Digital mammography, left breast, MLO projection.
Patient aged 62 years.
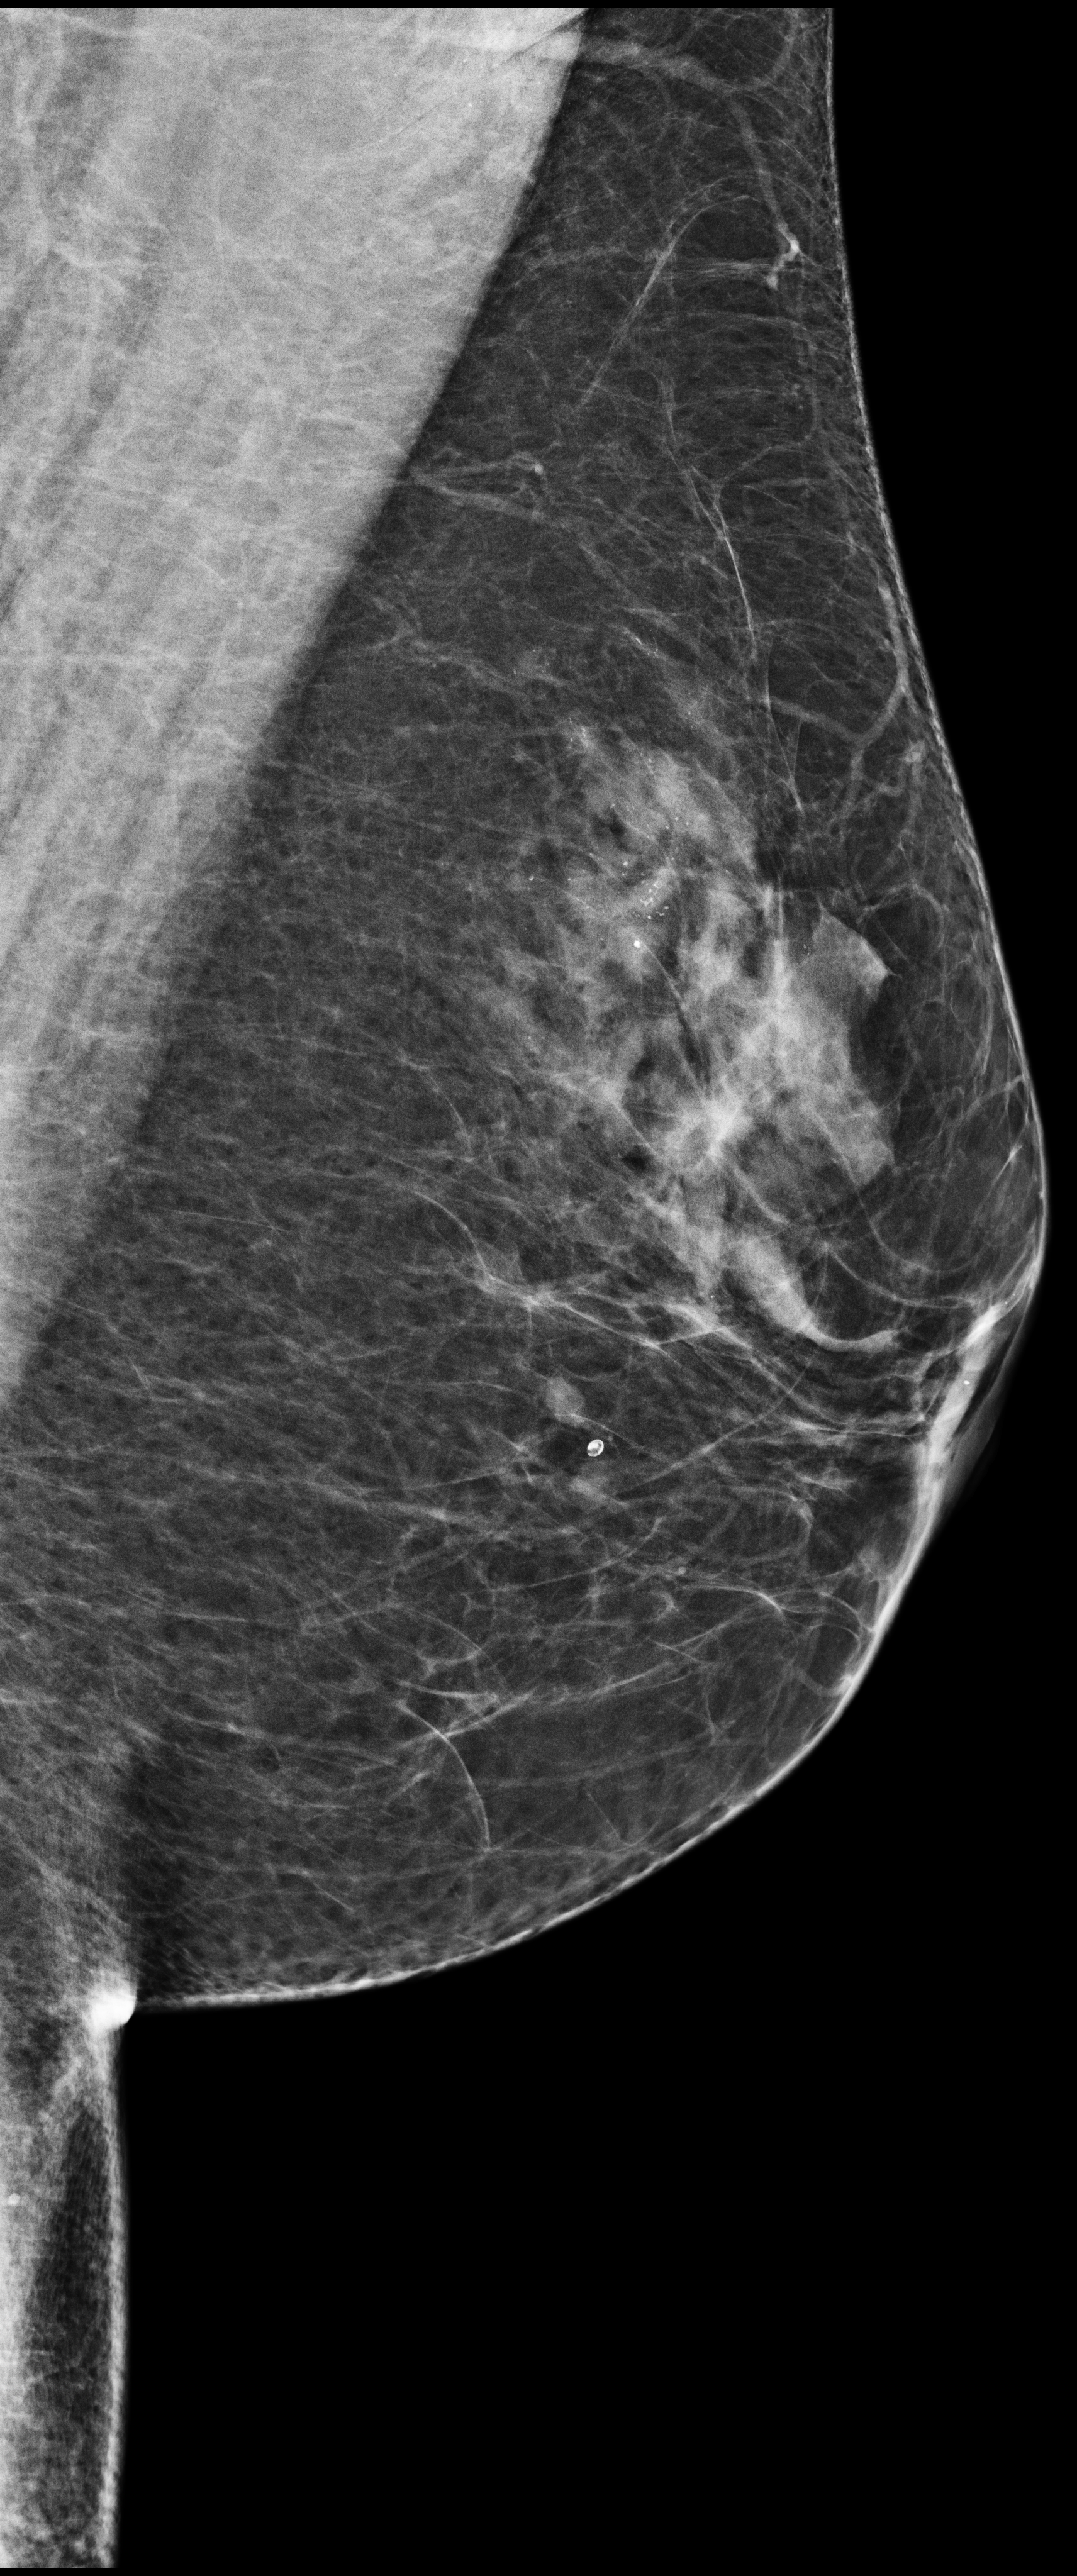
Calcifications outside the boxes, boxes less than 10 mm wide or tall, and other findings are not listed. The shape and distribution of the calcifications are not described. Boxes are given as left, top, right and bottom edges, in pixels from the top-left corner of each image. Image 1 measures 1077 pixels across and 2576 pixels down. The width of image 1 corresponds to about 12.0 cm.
Marked in image 1: calcifications, at (left=485, top=620, right=775, bottom=969).
The box measures about 32 x 39 mm (width x height).
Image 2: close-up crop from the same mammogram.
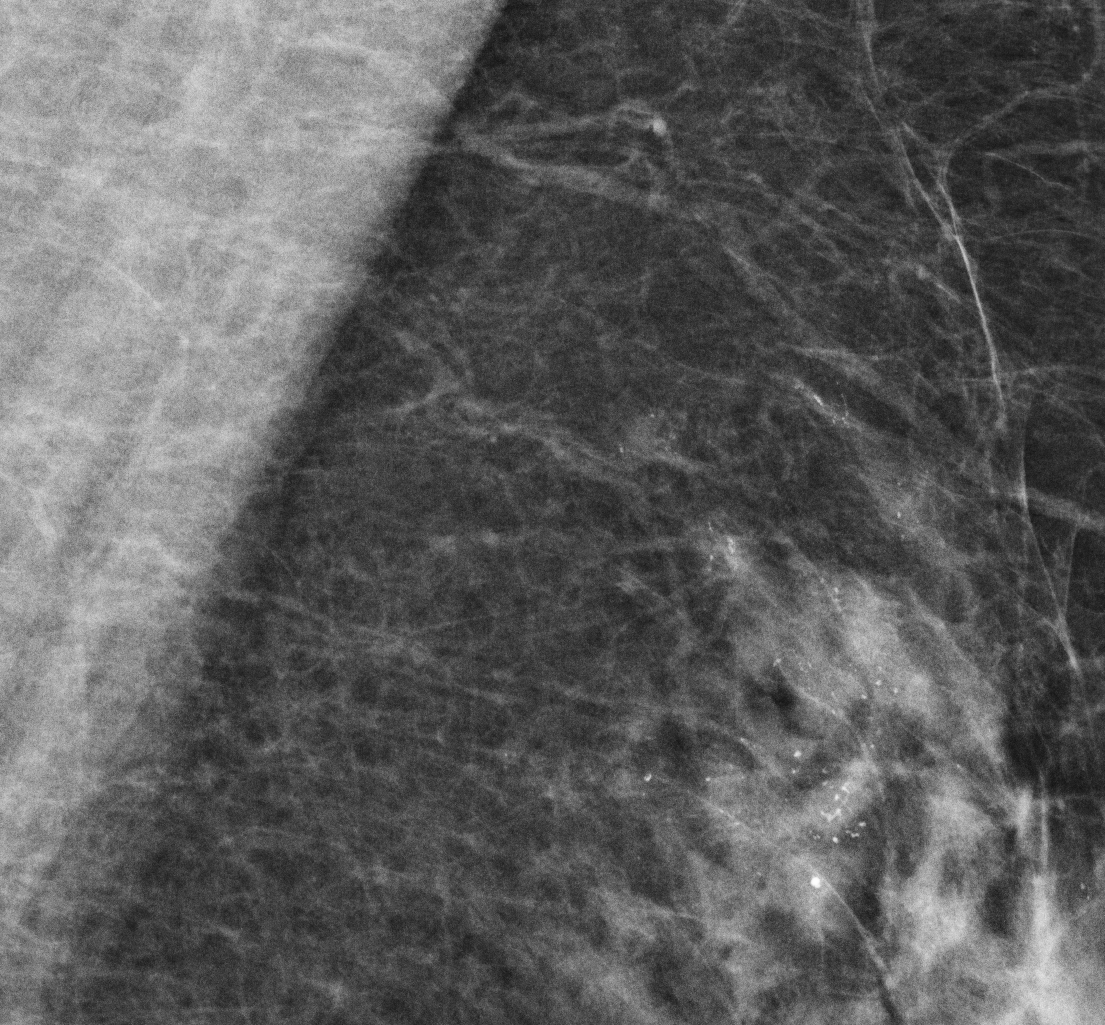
The marked calcifications lie within (left=574, top=367, right=1035, bottom=922) in image 2.